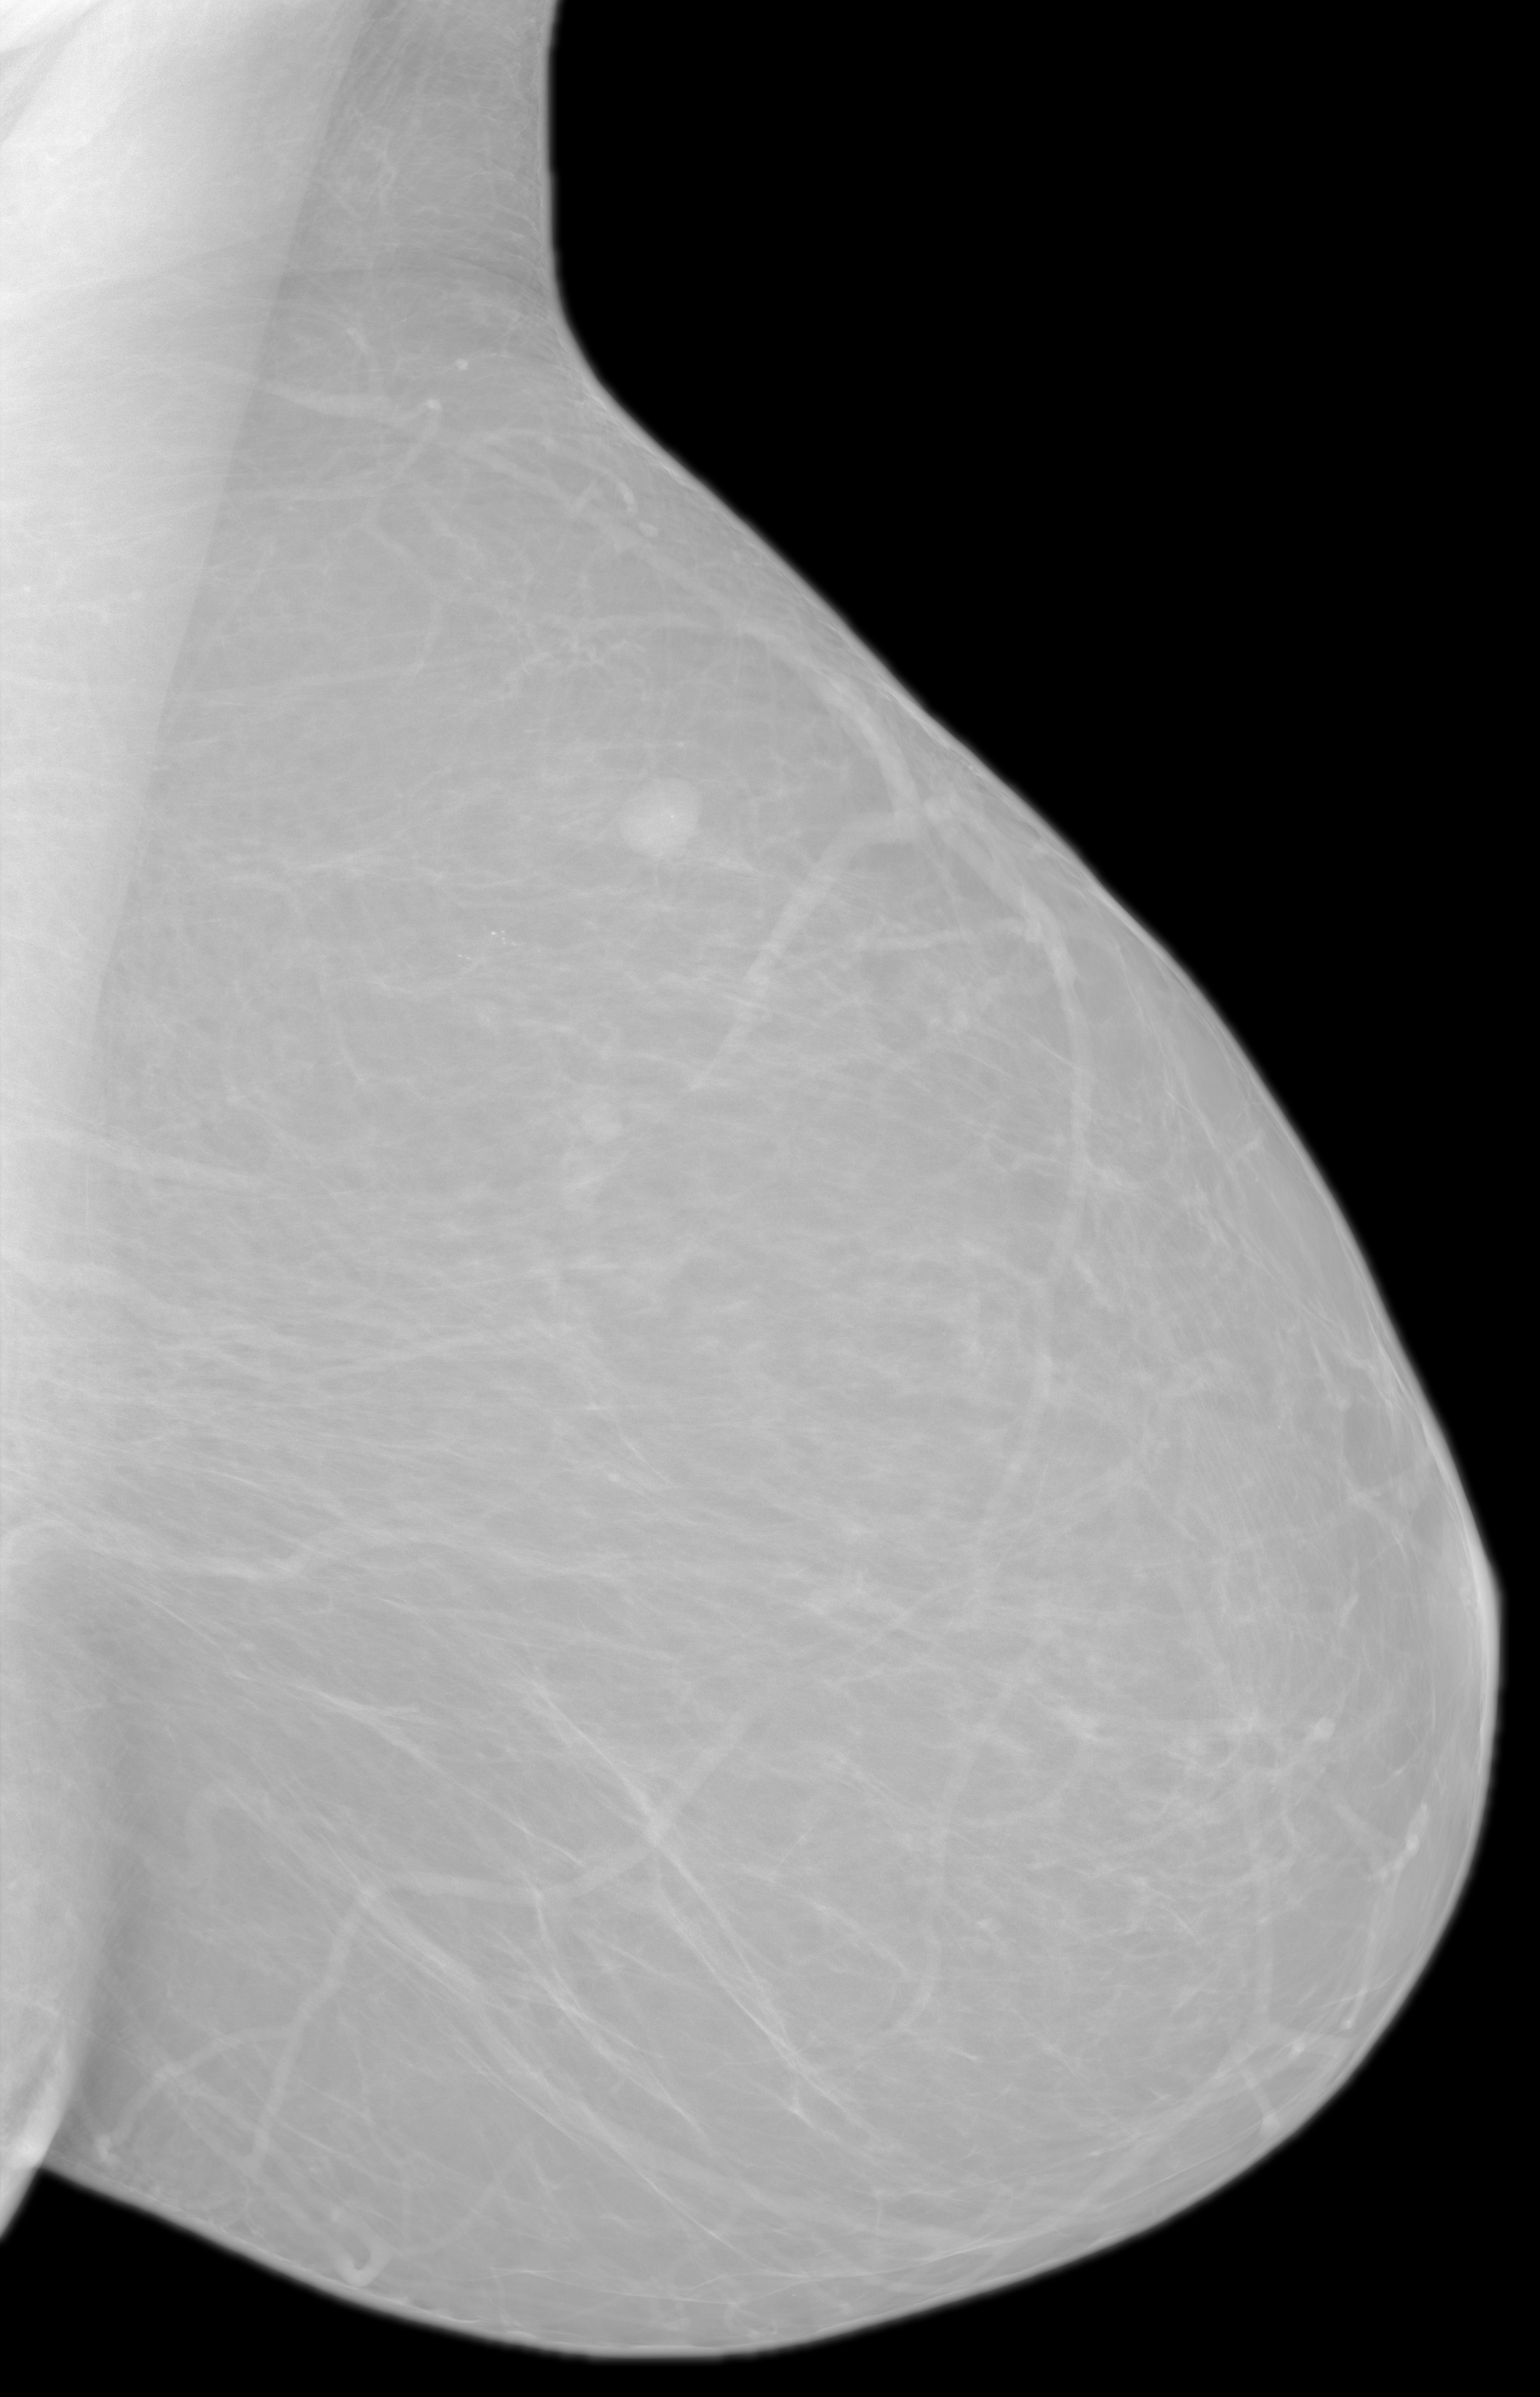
This is the mediolateral oblique (MLO) view of the left breast.
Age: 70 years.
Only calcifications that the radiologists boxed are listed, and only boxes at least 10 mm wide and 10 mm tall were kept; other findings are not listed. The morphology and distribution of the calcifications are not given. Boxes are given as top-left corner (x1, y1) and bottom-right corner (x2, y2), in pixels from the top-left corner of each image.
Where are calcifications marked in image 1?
The radiologists marked calcifications in image 1: {"x1": 430, "y1": 872, "x2": 562, "y2": 1031}.
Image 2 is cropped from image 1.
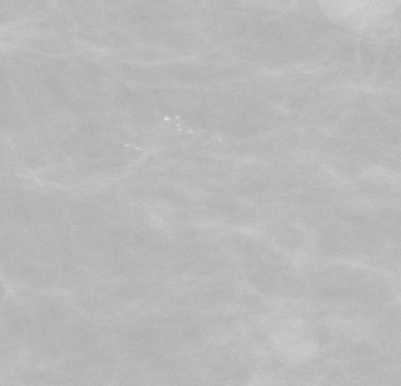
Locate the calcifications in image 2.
Within this crop (image 2) the box around the marked calcifications lies at {"x1": 92, "y1": 47, "x2": 247, "y2": 234}.